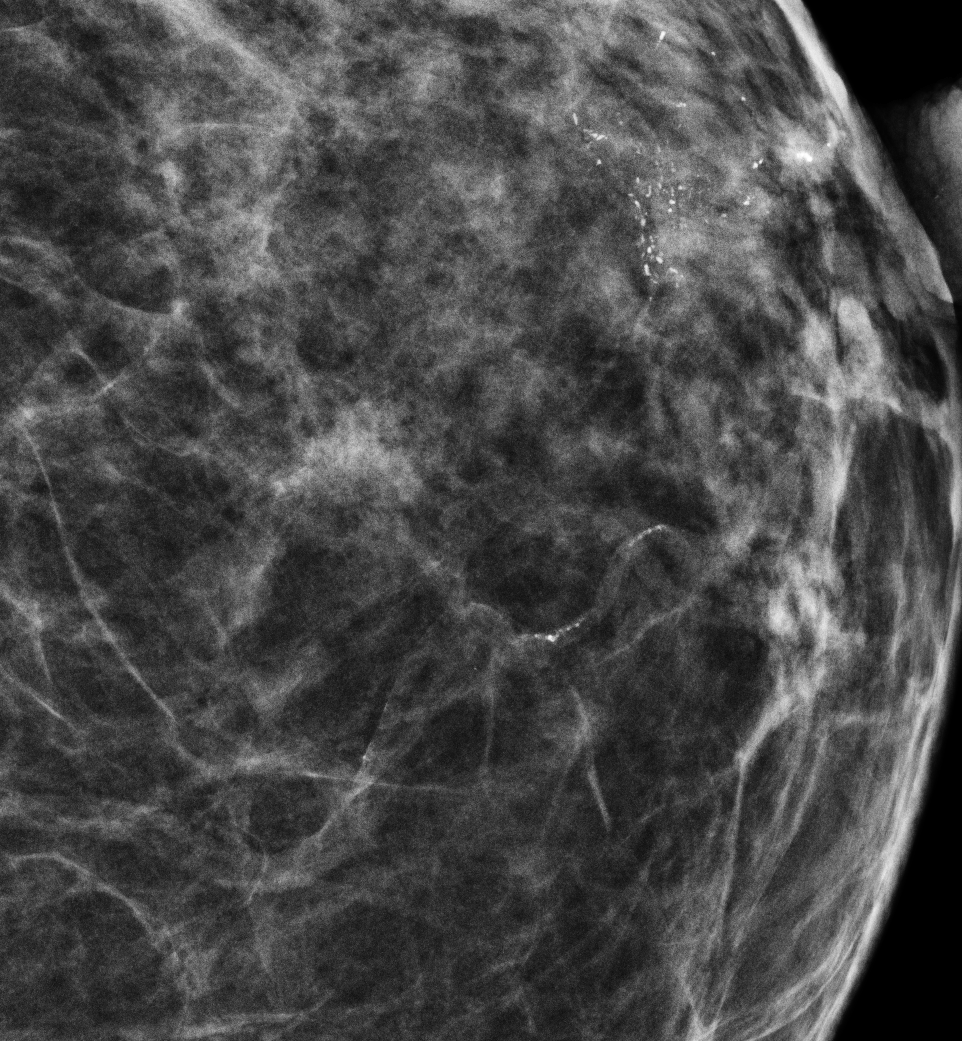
Cropped detail of a digital mammogram.
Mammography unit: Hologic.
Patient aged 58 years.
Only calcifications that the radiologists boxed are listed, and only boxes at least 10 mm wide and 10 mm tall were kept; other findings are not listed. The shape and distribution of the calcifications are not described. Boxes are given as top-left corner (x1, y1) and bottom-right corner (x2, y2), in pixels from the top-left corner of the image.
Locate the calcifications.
The radiologists marked microcalcifications: (x1=567, y1=70, x2=811, y2=322).